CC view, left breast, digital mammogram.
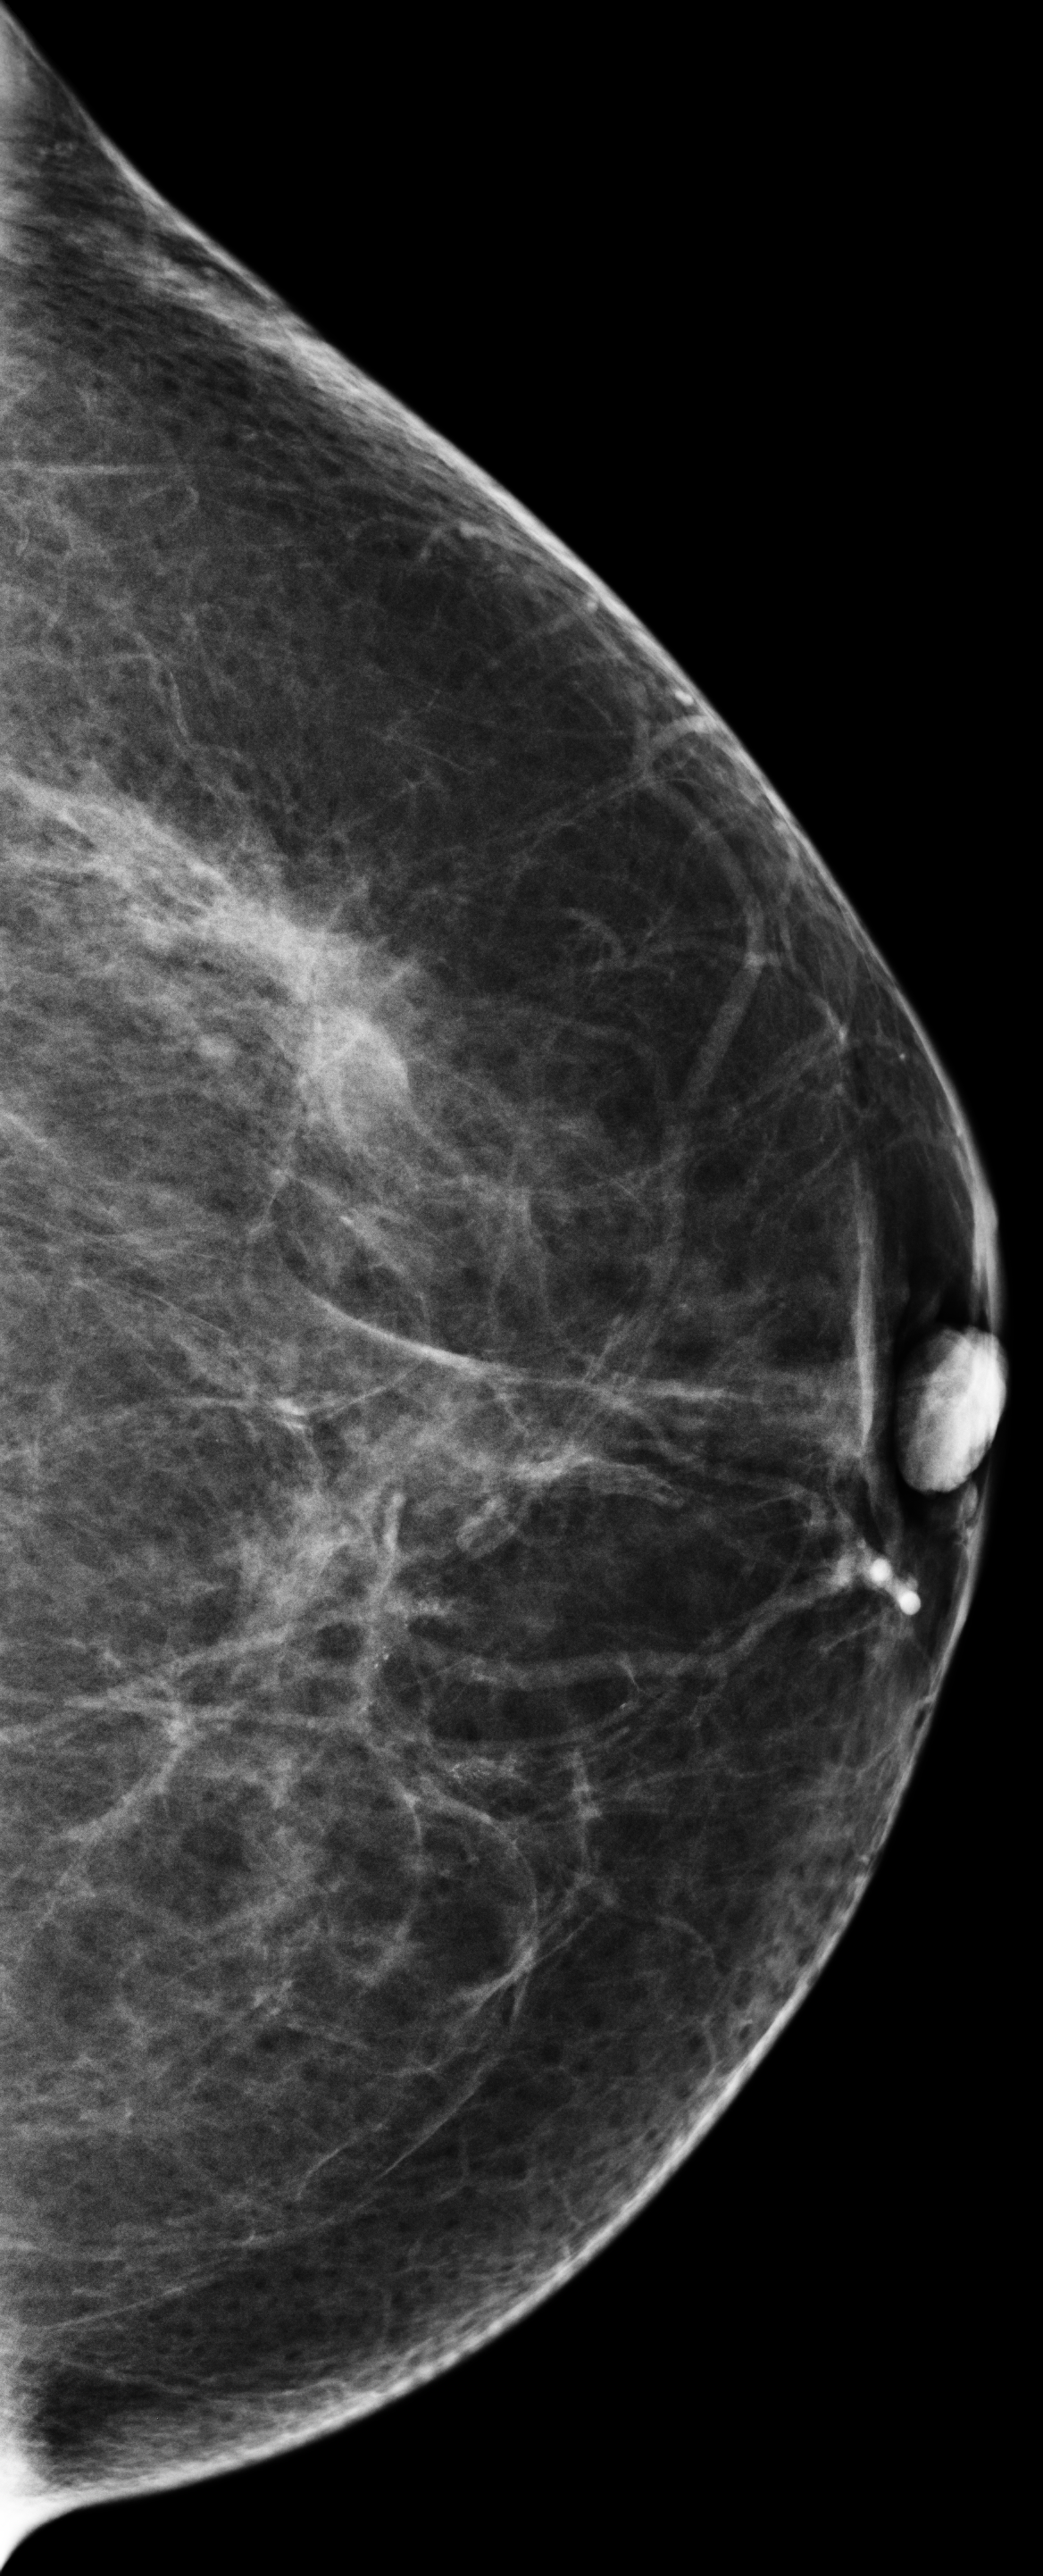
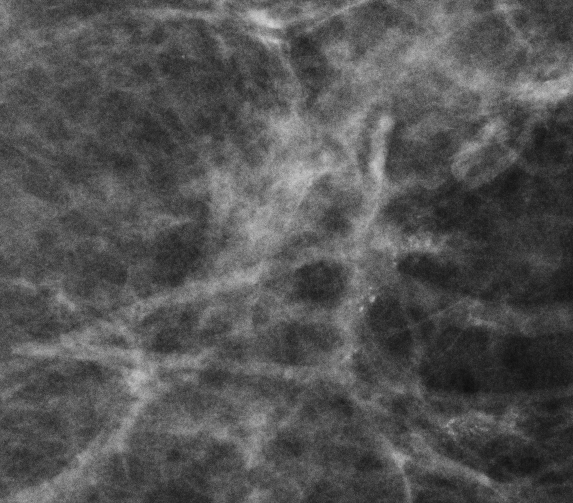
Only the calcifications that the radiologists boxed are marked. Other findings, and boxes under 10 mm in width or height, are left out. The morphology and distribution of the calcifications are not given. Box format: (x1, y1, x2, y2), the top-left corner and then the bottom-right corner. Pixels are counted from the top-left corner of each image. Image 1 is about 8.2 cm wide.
Marked microcalcifications in image 1: (346, 1604, 538, 1794)
Box size (width x height): about 15 x 15 mm
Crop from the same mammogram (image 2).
Marked microcalcifications in image 2: (328, 240, 543, 452)